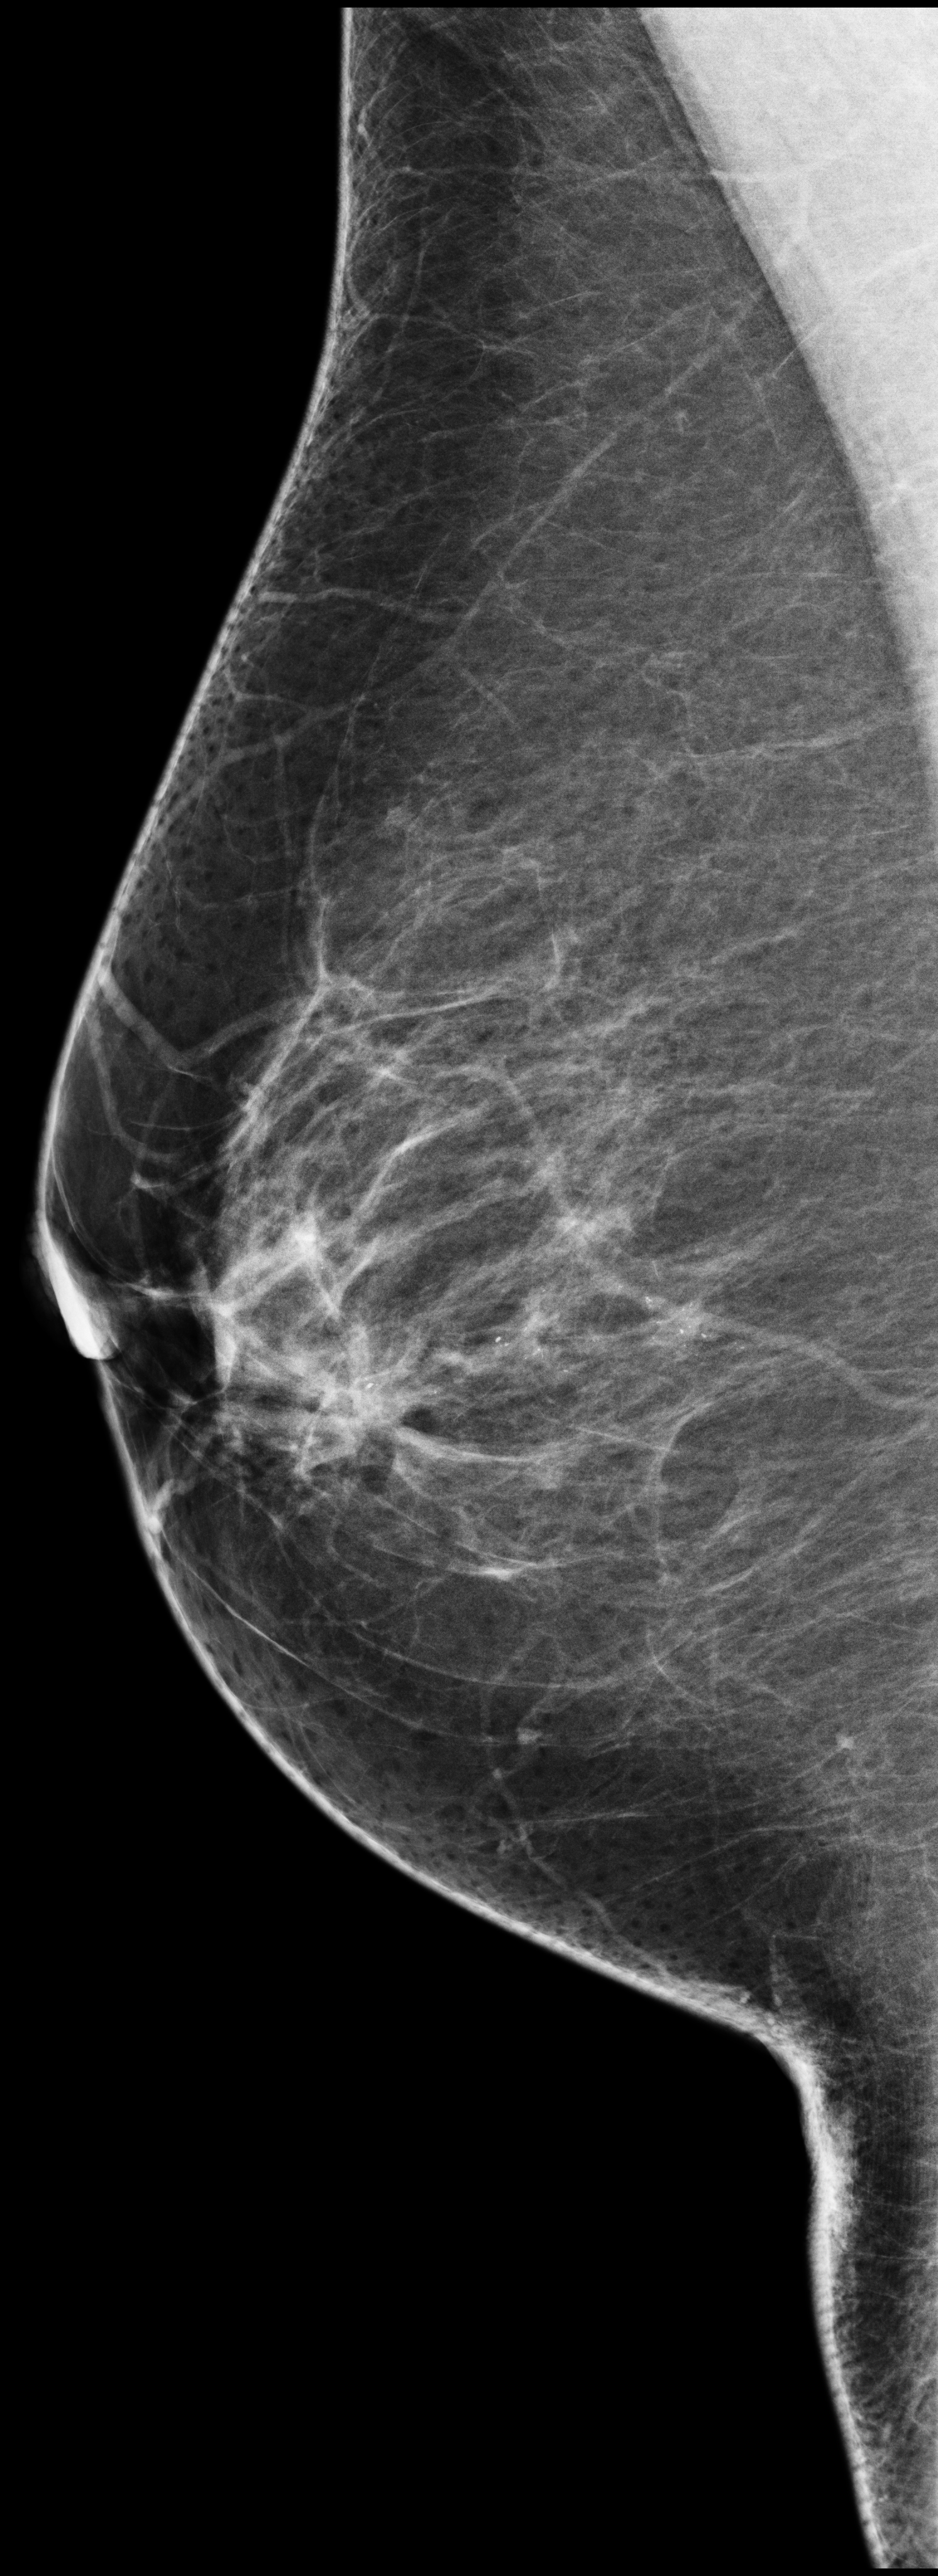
Mammogram of the right breast, mediolateral oblique (MLO) view.
Mammography unit: Hologic.
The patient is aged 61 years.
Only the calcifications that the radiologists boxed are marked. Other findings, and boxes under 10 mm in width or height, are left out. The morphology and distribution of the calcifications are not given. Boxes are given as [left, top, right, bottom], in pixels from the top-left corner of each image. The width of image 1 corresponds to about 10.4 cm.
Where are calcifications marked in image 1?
The radiologists marked microcalcifications in image 1: [605, 1283, 753, 1378].
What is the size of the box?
The box measures about 16 x 11 mm (width x height).
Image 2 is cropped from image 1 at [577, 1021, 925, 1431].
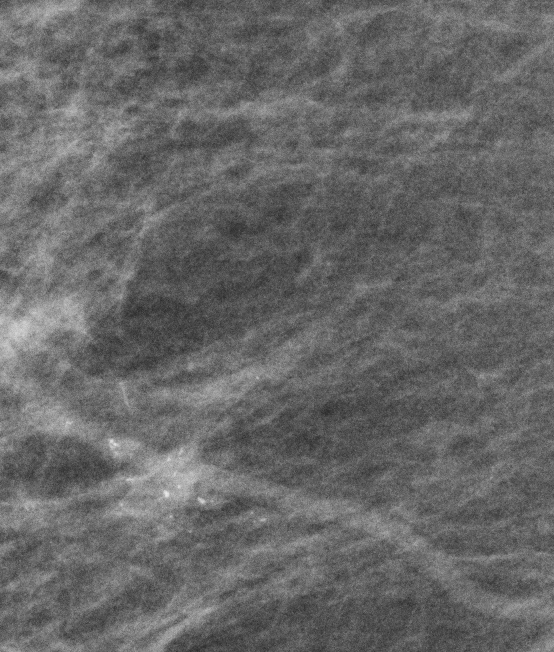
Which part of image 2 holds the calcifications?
In image 2, the box around the marked calcifications lies at [45, 417, 279, 568].